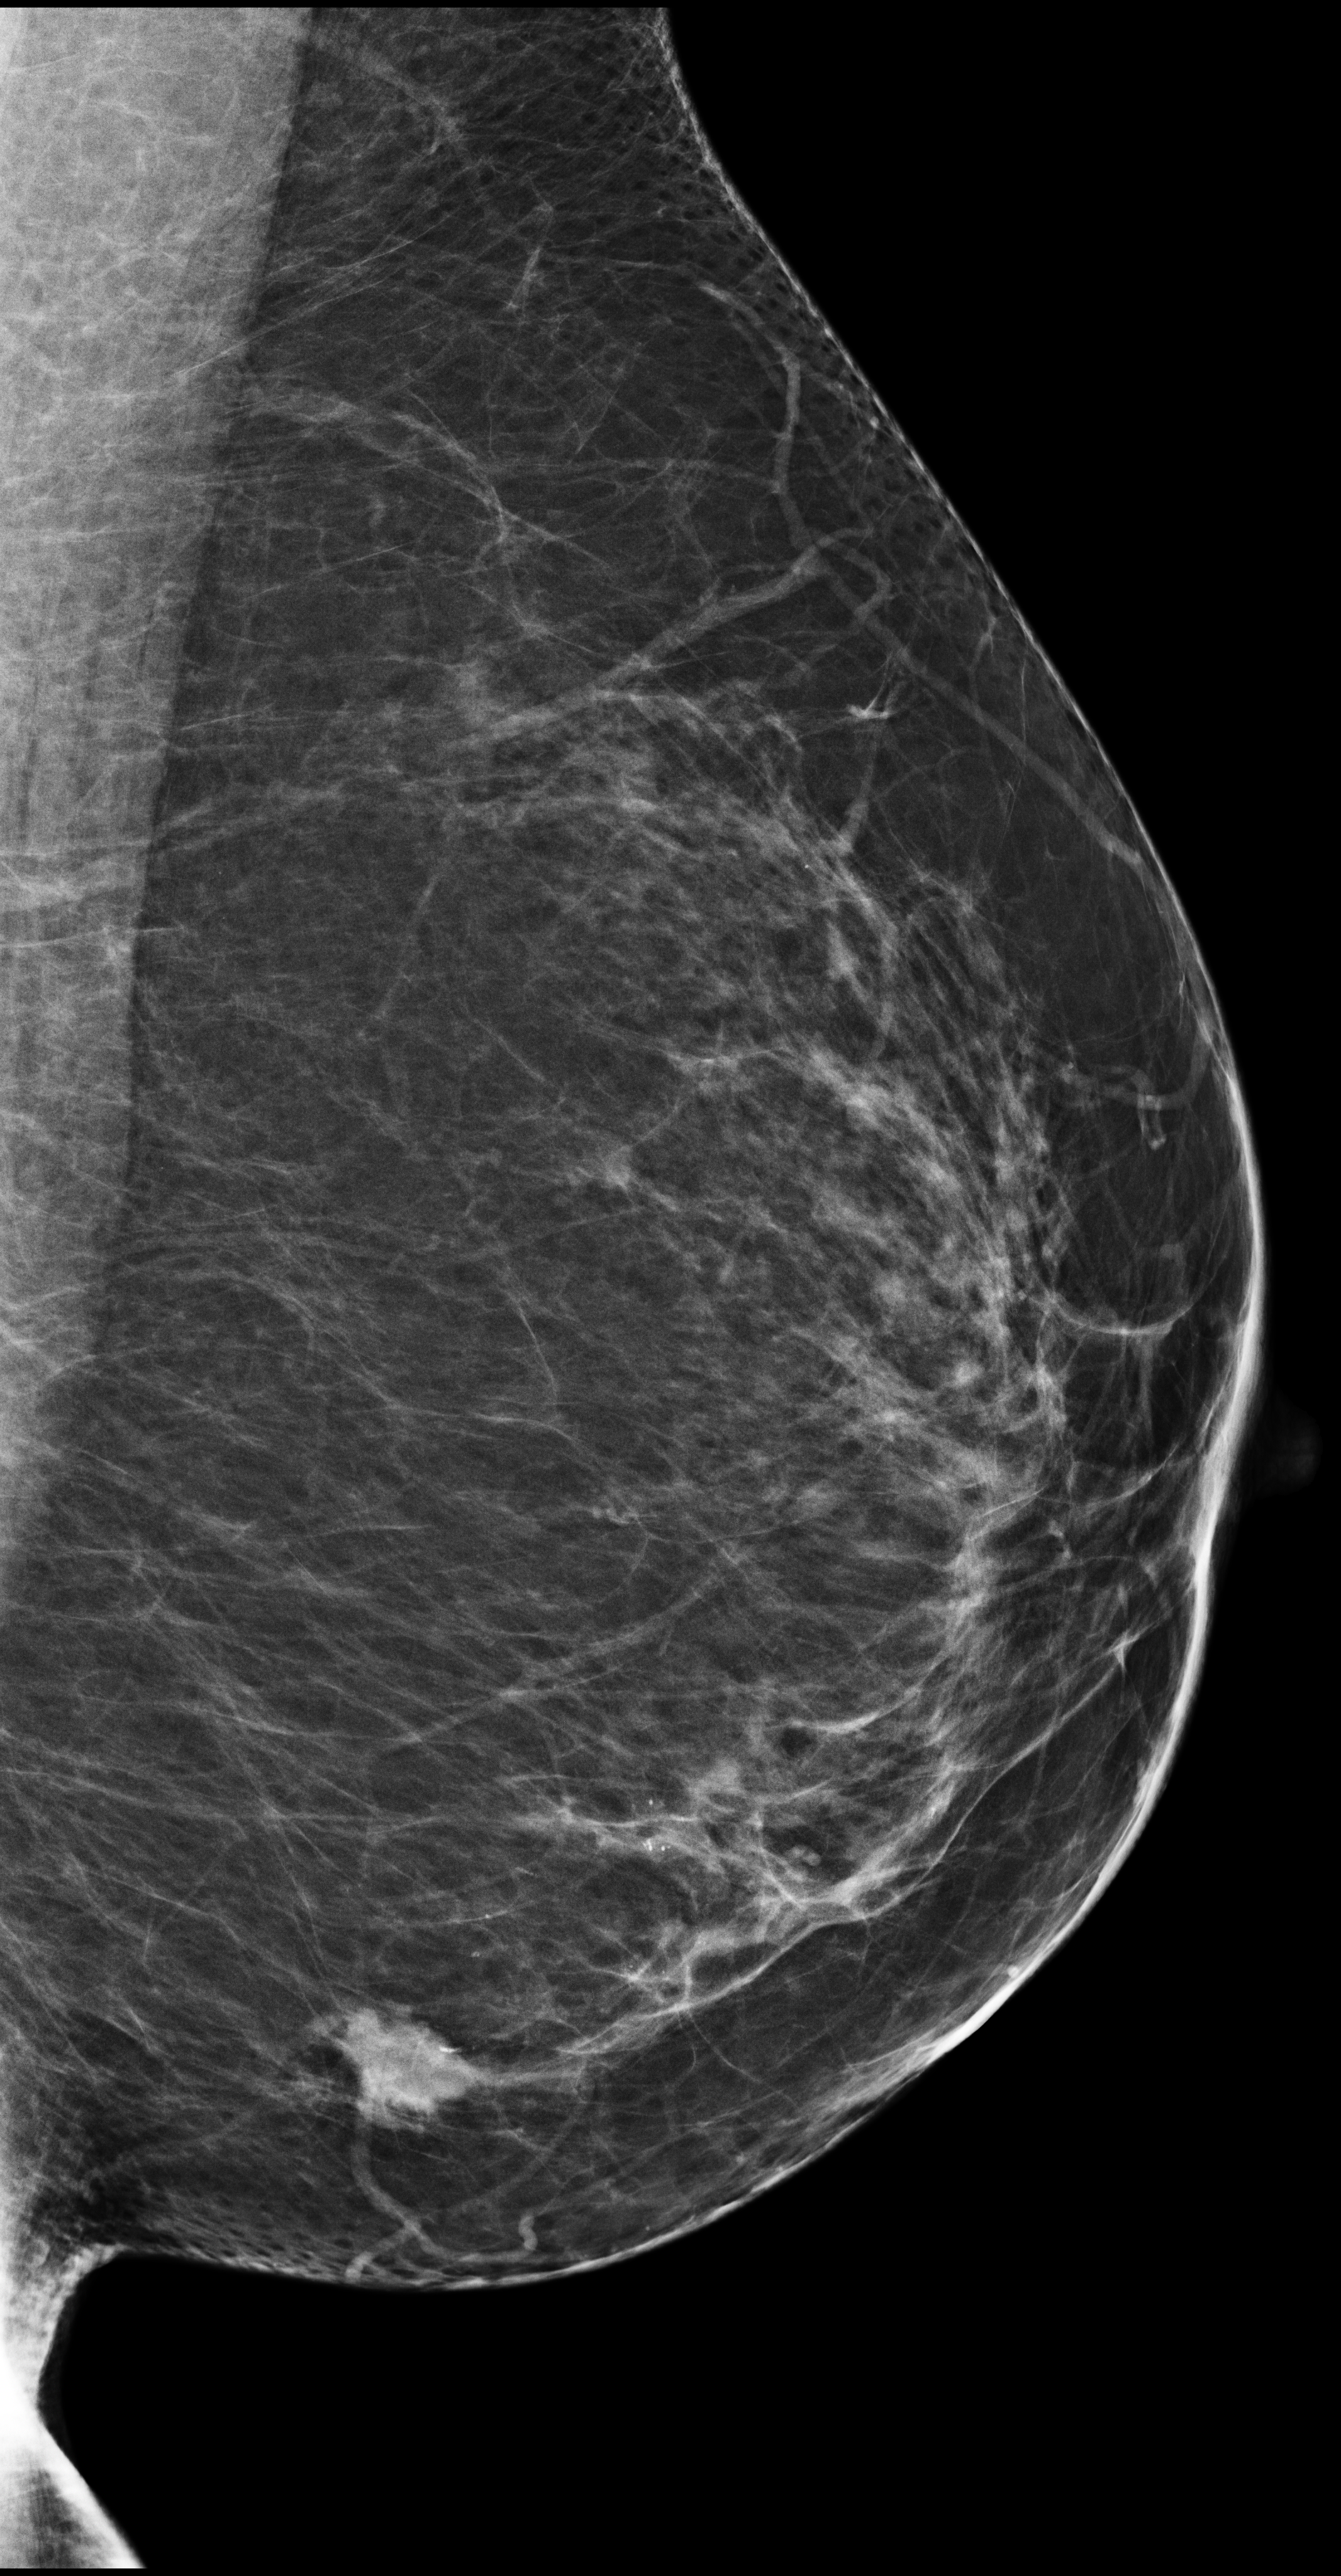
This is the mediolateral oblique (MLO) view of the left breast.
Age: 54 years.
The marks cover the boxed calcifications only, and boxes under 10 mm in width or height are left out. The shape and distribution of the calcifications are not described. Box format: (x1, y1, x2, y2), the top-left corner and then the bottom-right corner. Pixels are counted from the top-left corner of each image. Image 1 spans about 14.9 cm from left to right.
Calcifications are marked in image 1 (one box): (608, 1775, 709, 1887).
The box measures about 11 x 13 mm (width x height).
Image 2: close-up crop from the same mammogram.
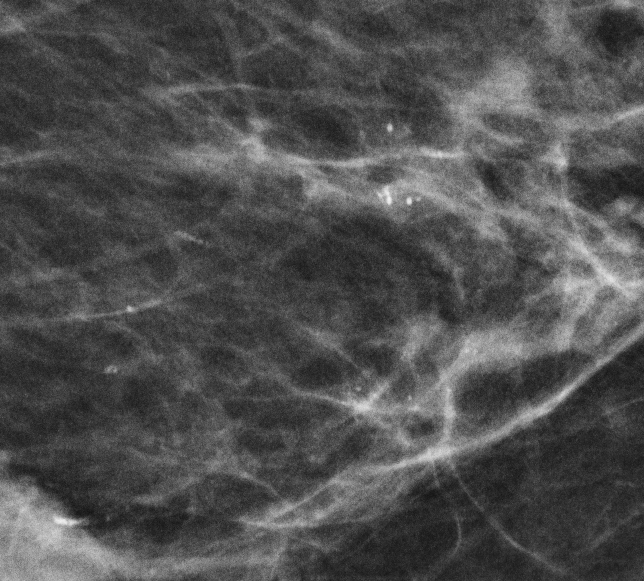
In image 2, the box around the marked calcifications lies at (321, 84, 483, 263).